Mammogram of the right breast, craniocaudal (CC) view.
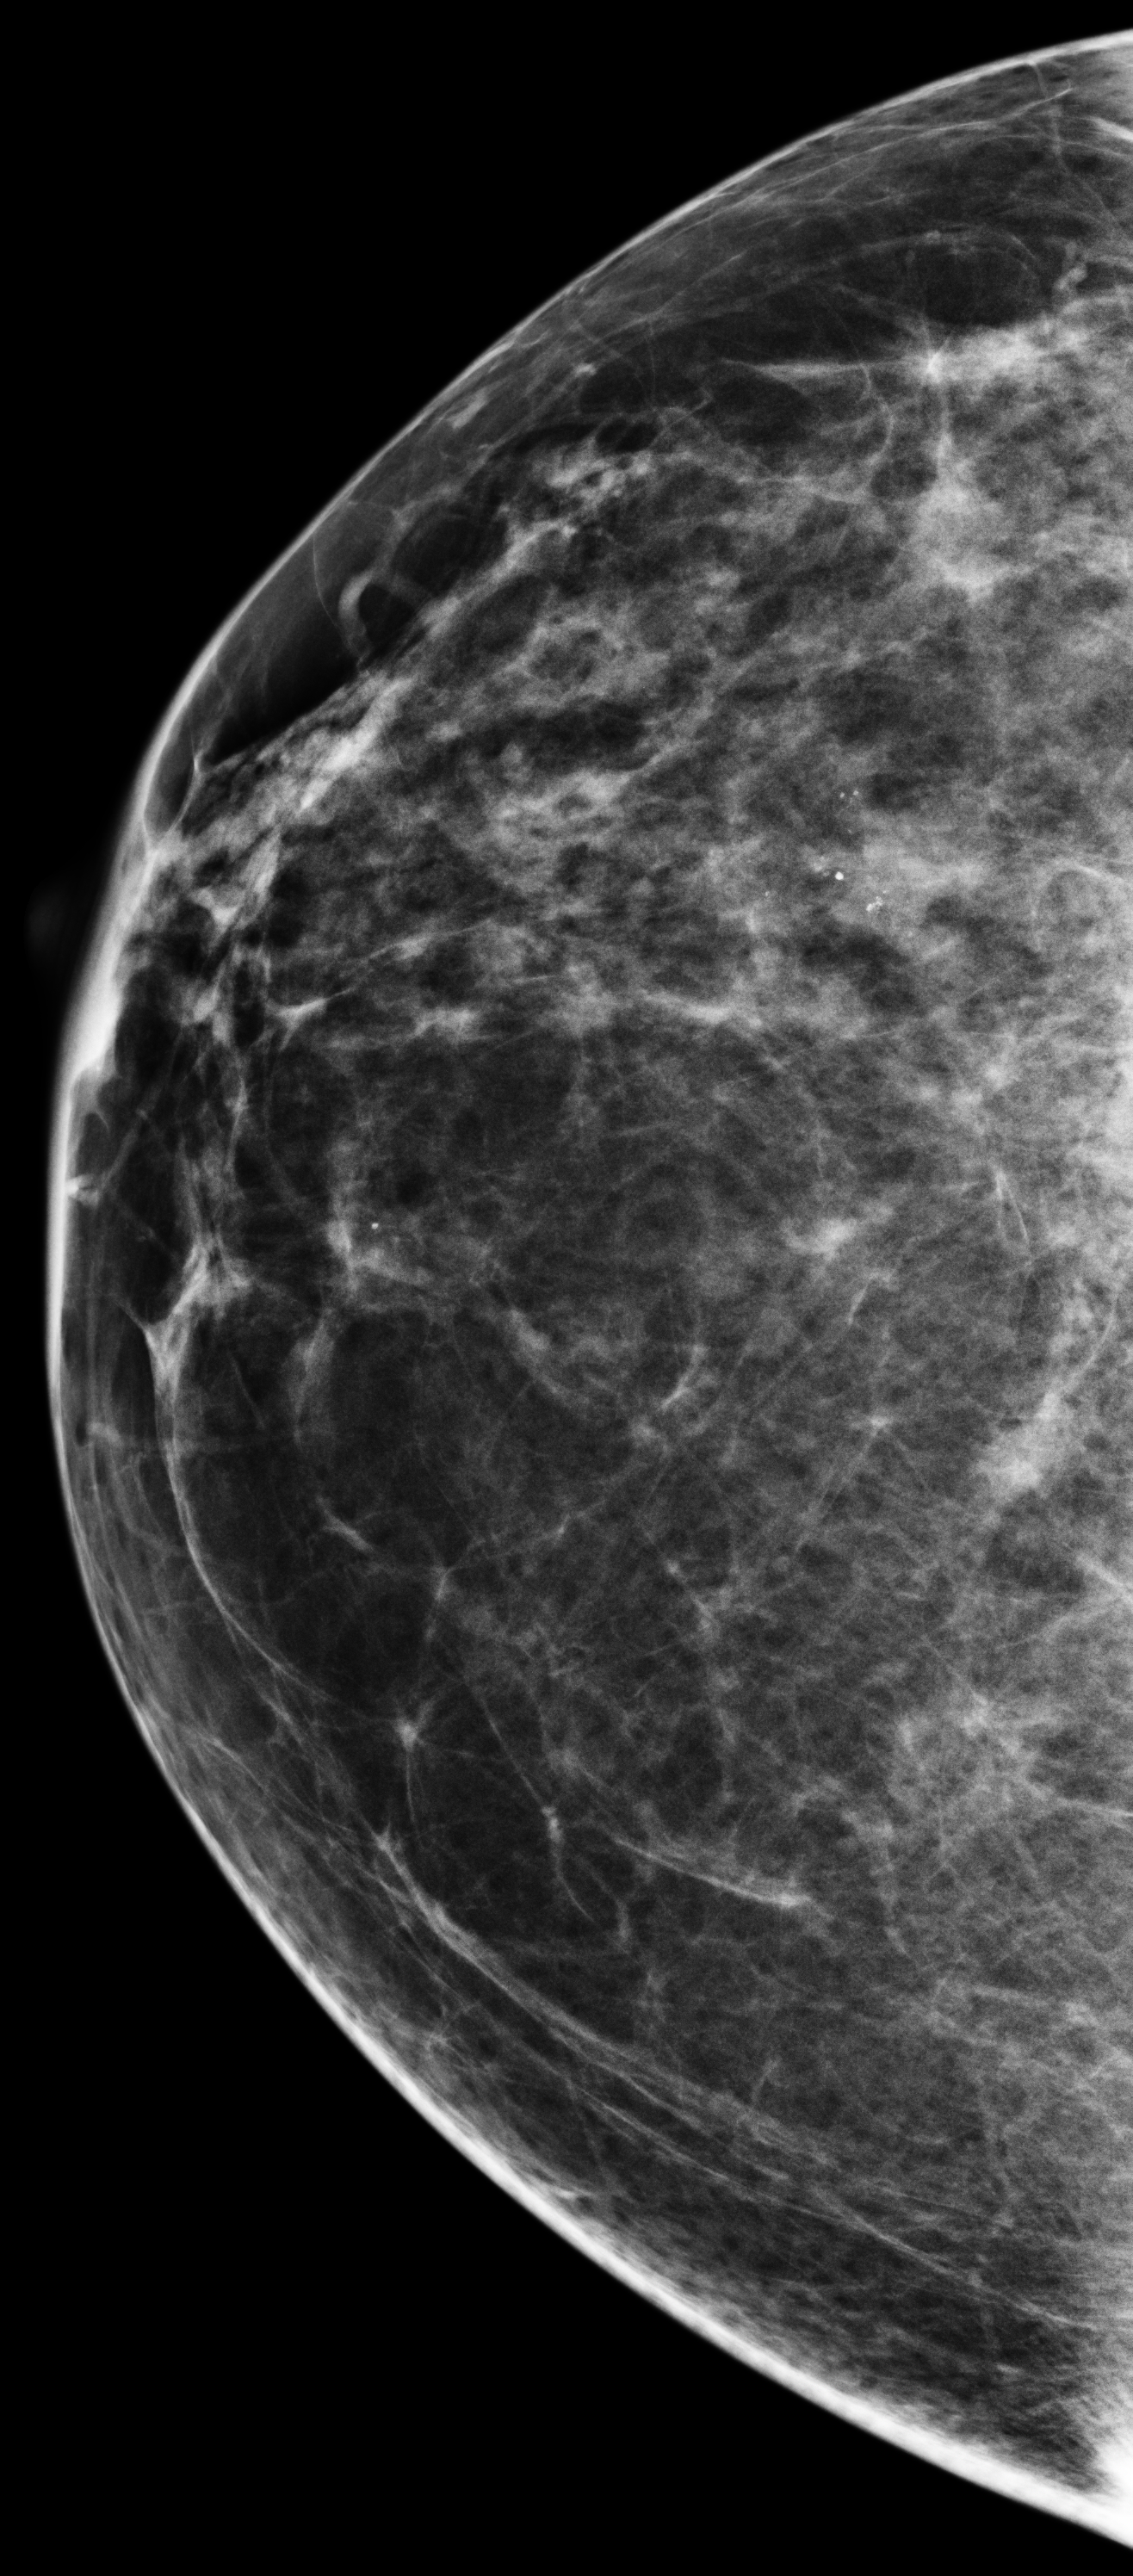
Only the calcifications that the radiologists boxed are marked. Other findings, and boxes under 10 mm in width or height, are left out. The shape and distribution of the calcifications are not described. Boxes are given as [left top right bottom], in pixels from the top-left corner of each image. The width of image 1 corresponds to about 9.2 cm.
Marked calcifications in image 1: [739 777 952 953]
Box size (width x height): about 17 x 14 mm
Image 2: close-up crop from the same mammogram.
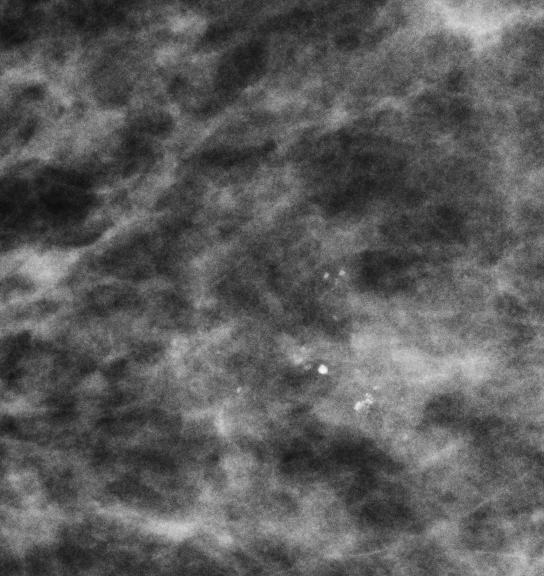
Marked calcifications in image 2: [206 254 454 459]